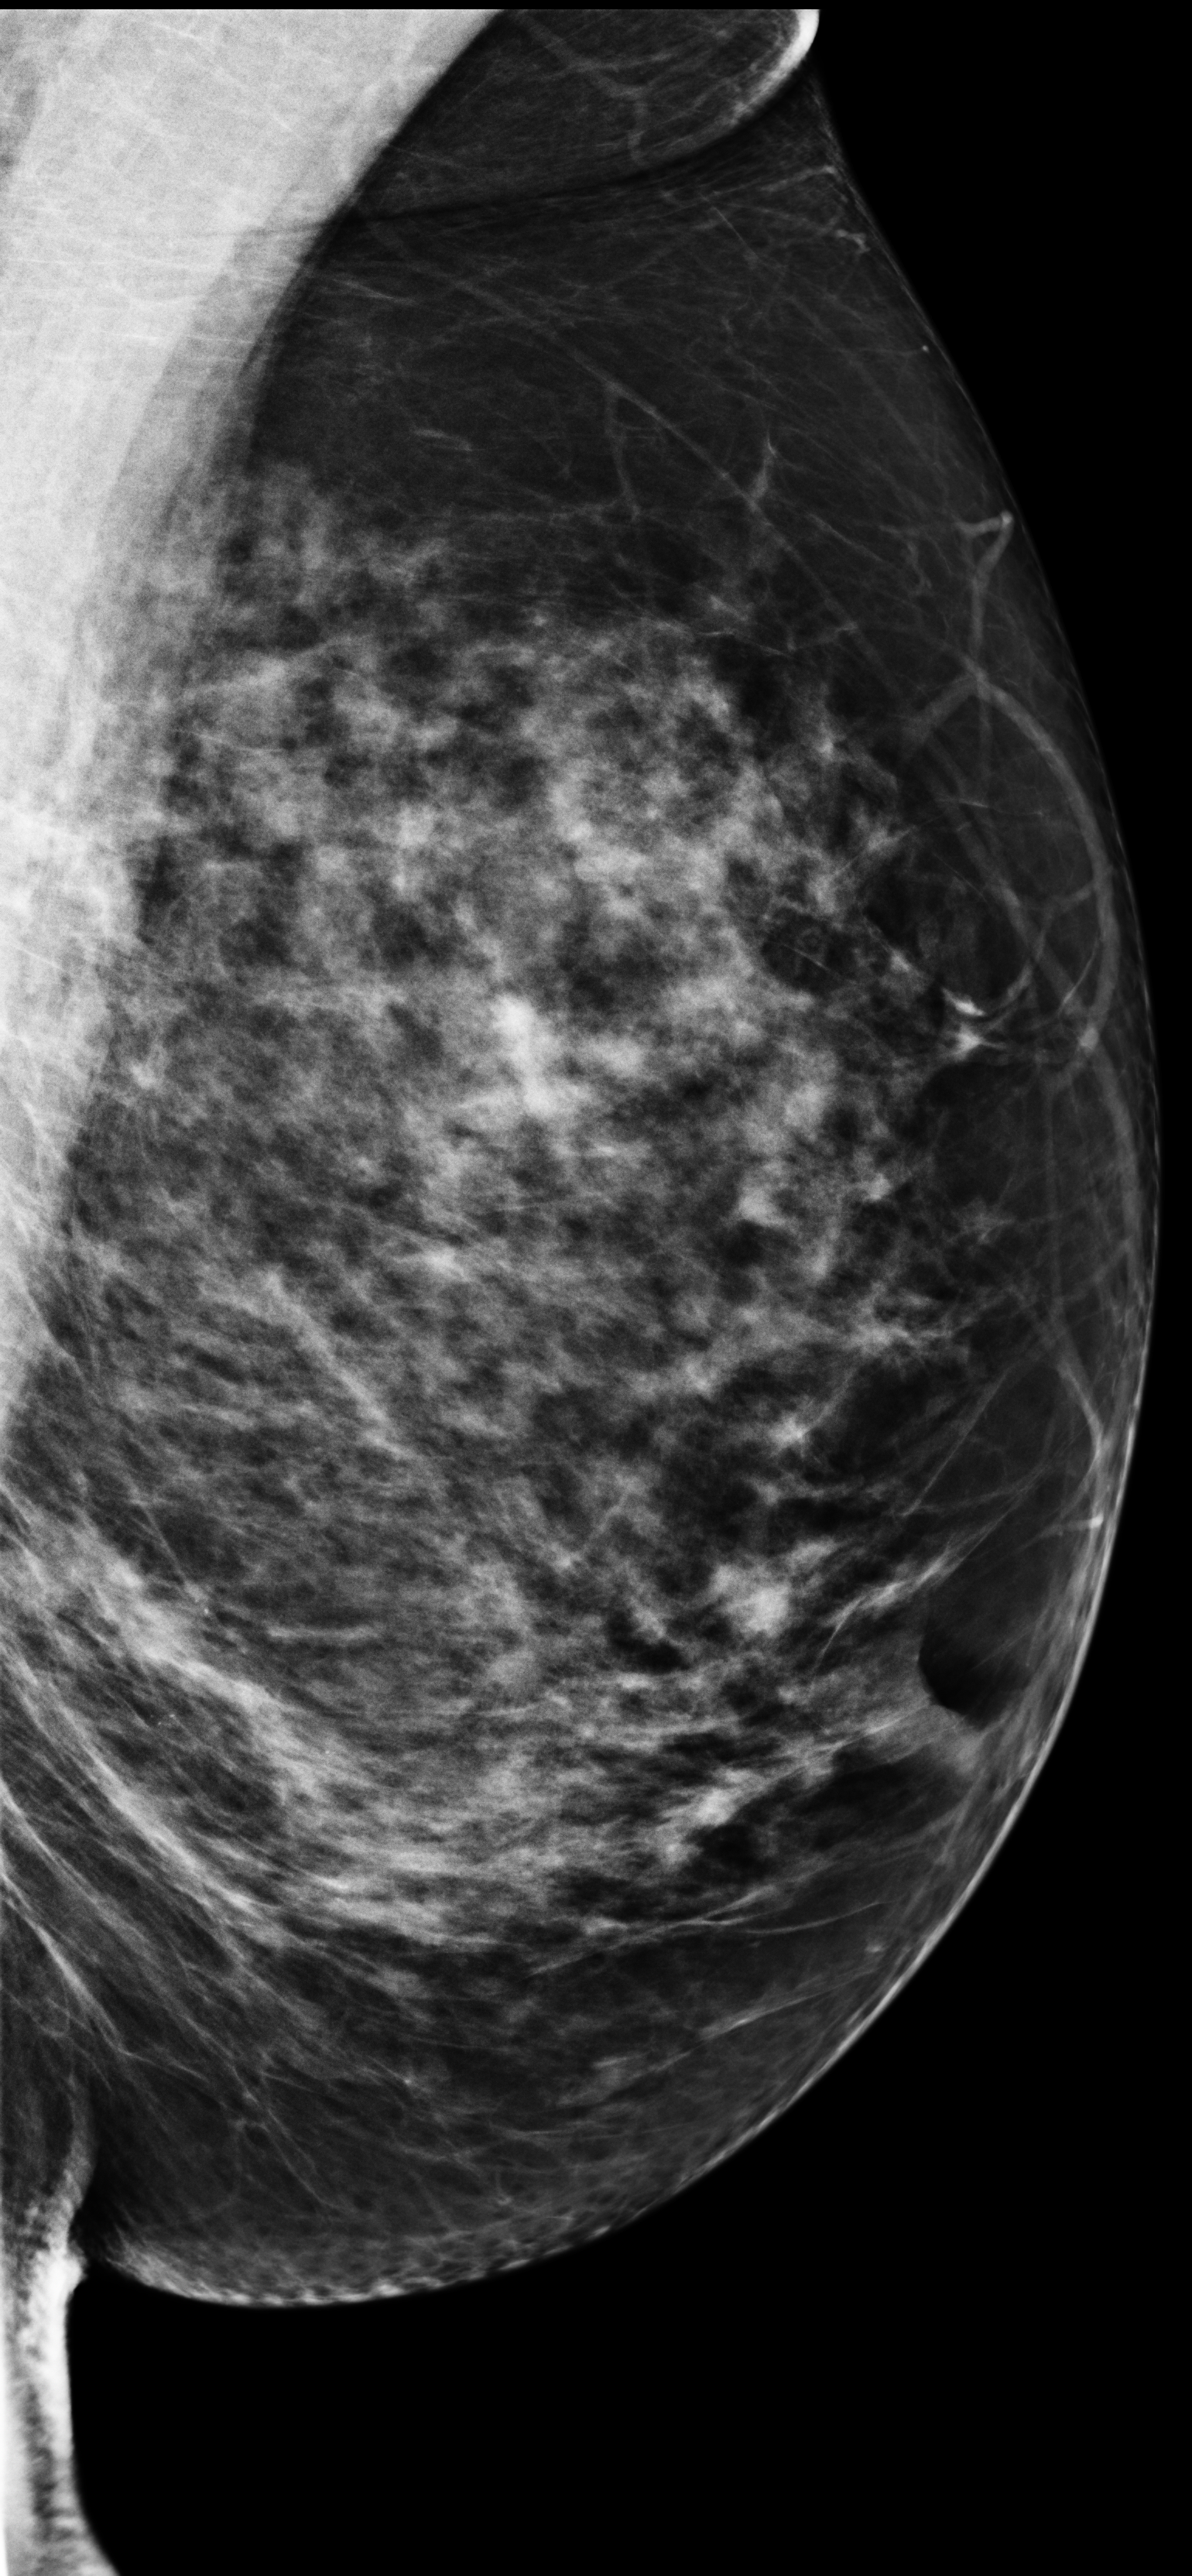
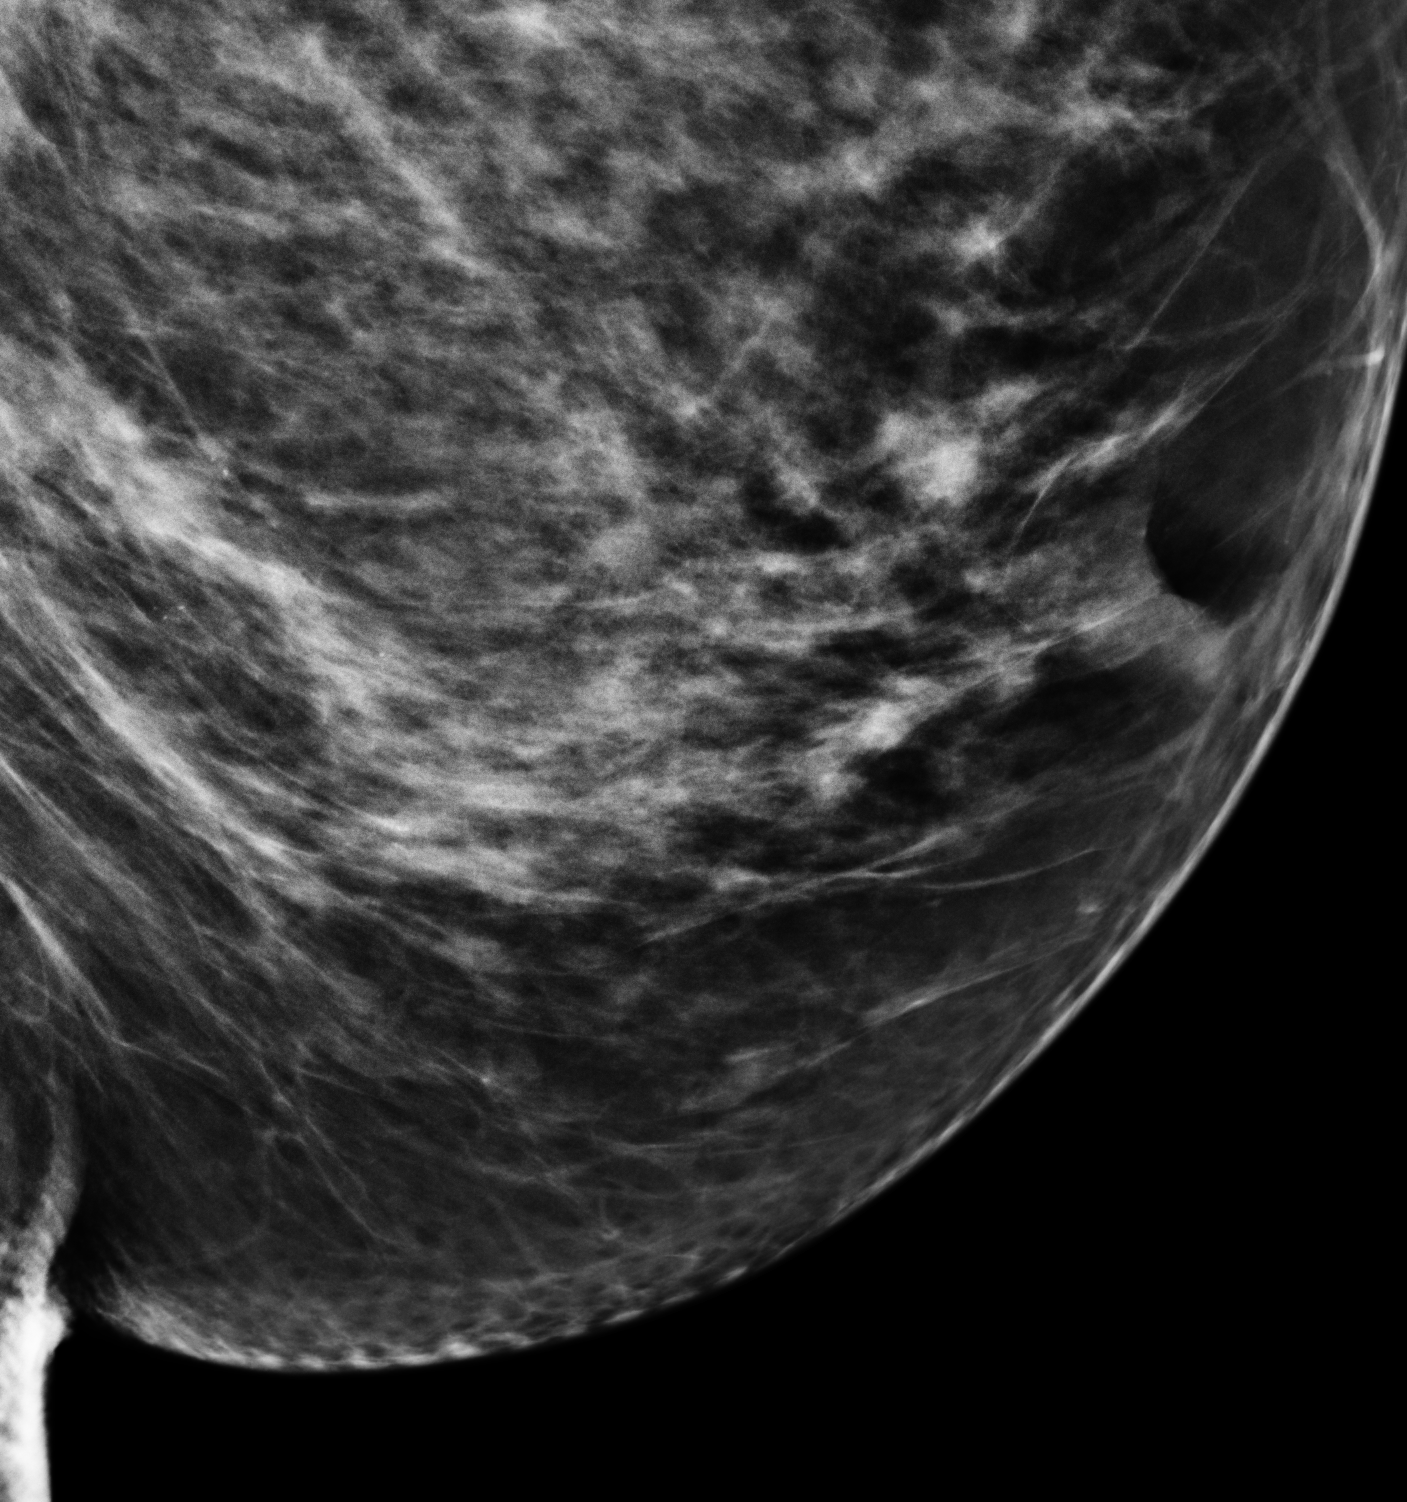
This is the mediolateral oblique (MLO) view of the left breast.
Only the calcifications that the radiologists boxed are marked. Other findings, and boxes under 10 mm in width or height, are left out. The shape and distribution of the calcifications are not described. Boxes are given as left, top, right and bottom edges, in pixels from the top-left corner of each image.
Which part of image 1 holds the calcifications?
The radiologists marked calcifications in image 1: {"left": 118, "top": 1590, "right": 565, "bottom": 1934}.
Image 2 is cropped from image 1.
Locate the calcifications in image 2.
Within this crop (image 2) the box around the marked calcifications lies at {"left": 111, "top": 445, "right": 689, "bottom": 890}.